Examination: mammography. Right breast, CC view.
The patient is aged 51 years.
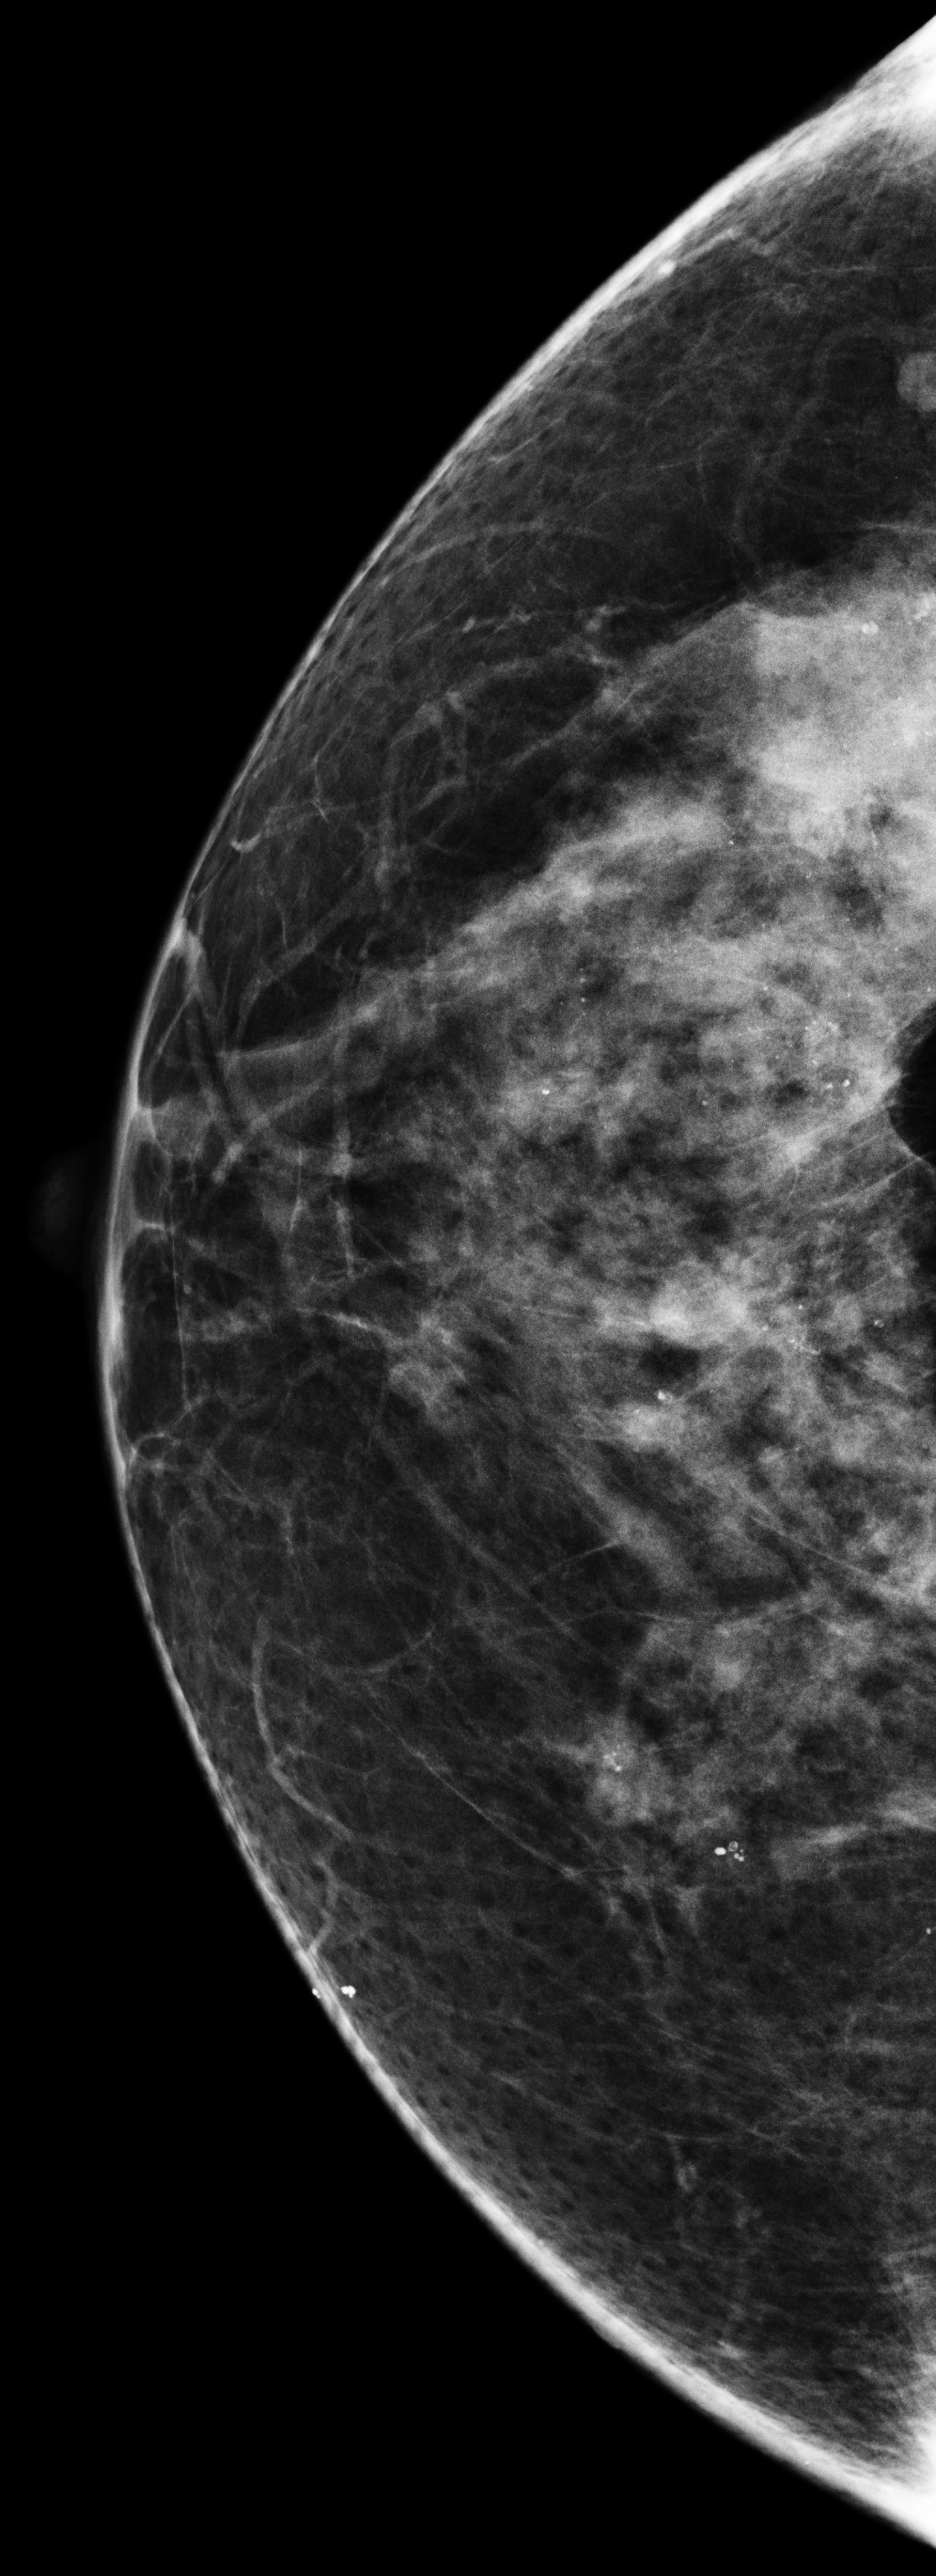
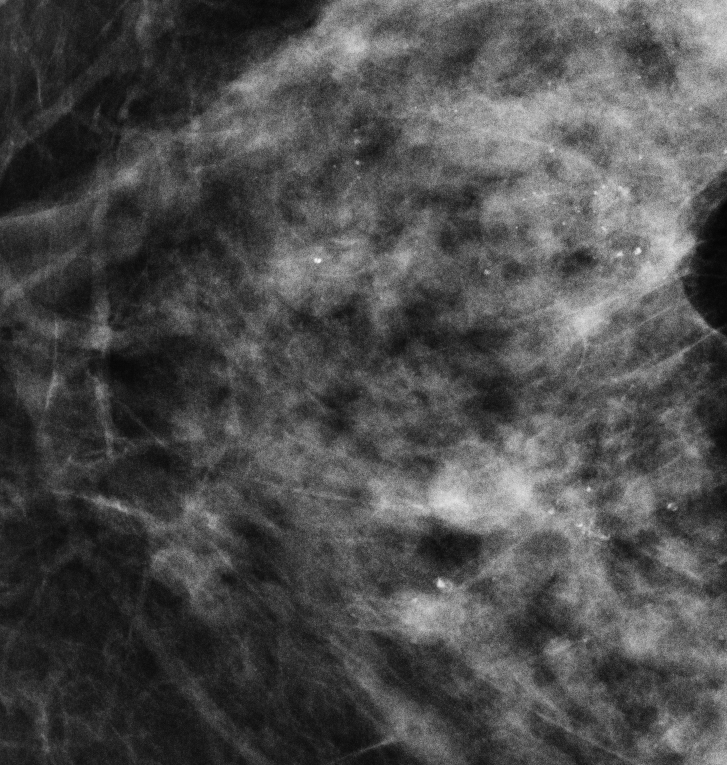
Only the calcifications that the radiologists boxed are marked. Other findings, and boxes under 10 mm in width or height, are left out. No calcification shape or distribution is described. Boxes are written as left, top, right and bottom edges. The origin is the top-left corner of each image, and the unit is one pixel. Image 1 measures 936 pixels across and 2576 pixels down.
Marked in image 1: microcalcifications, at (left=730, top=914, right=886, bottom=1288).
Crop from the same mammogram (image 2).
Microcalcifications are marked in image 2 (one box): (left=514, top=71, right=680, bottom=469).